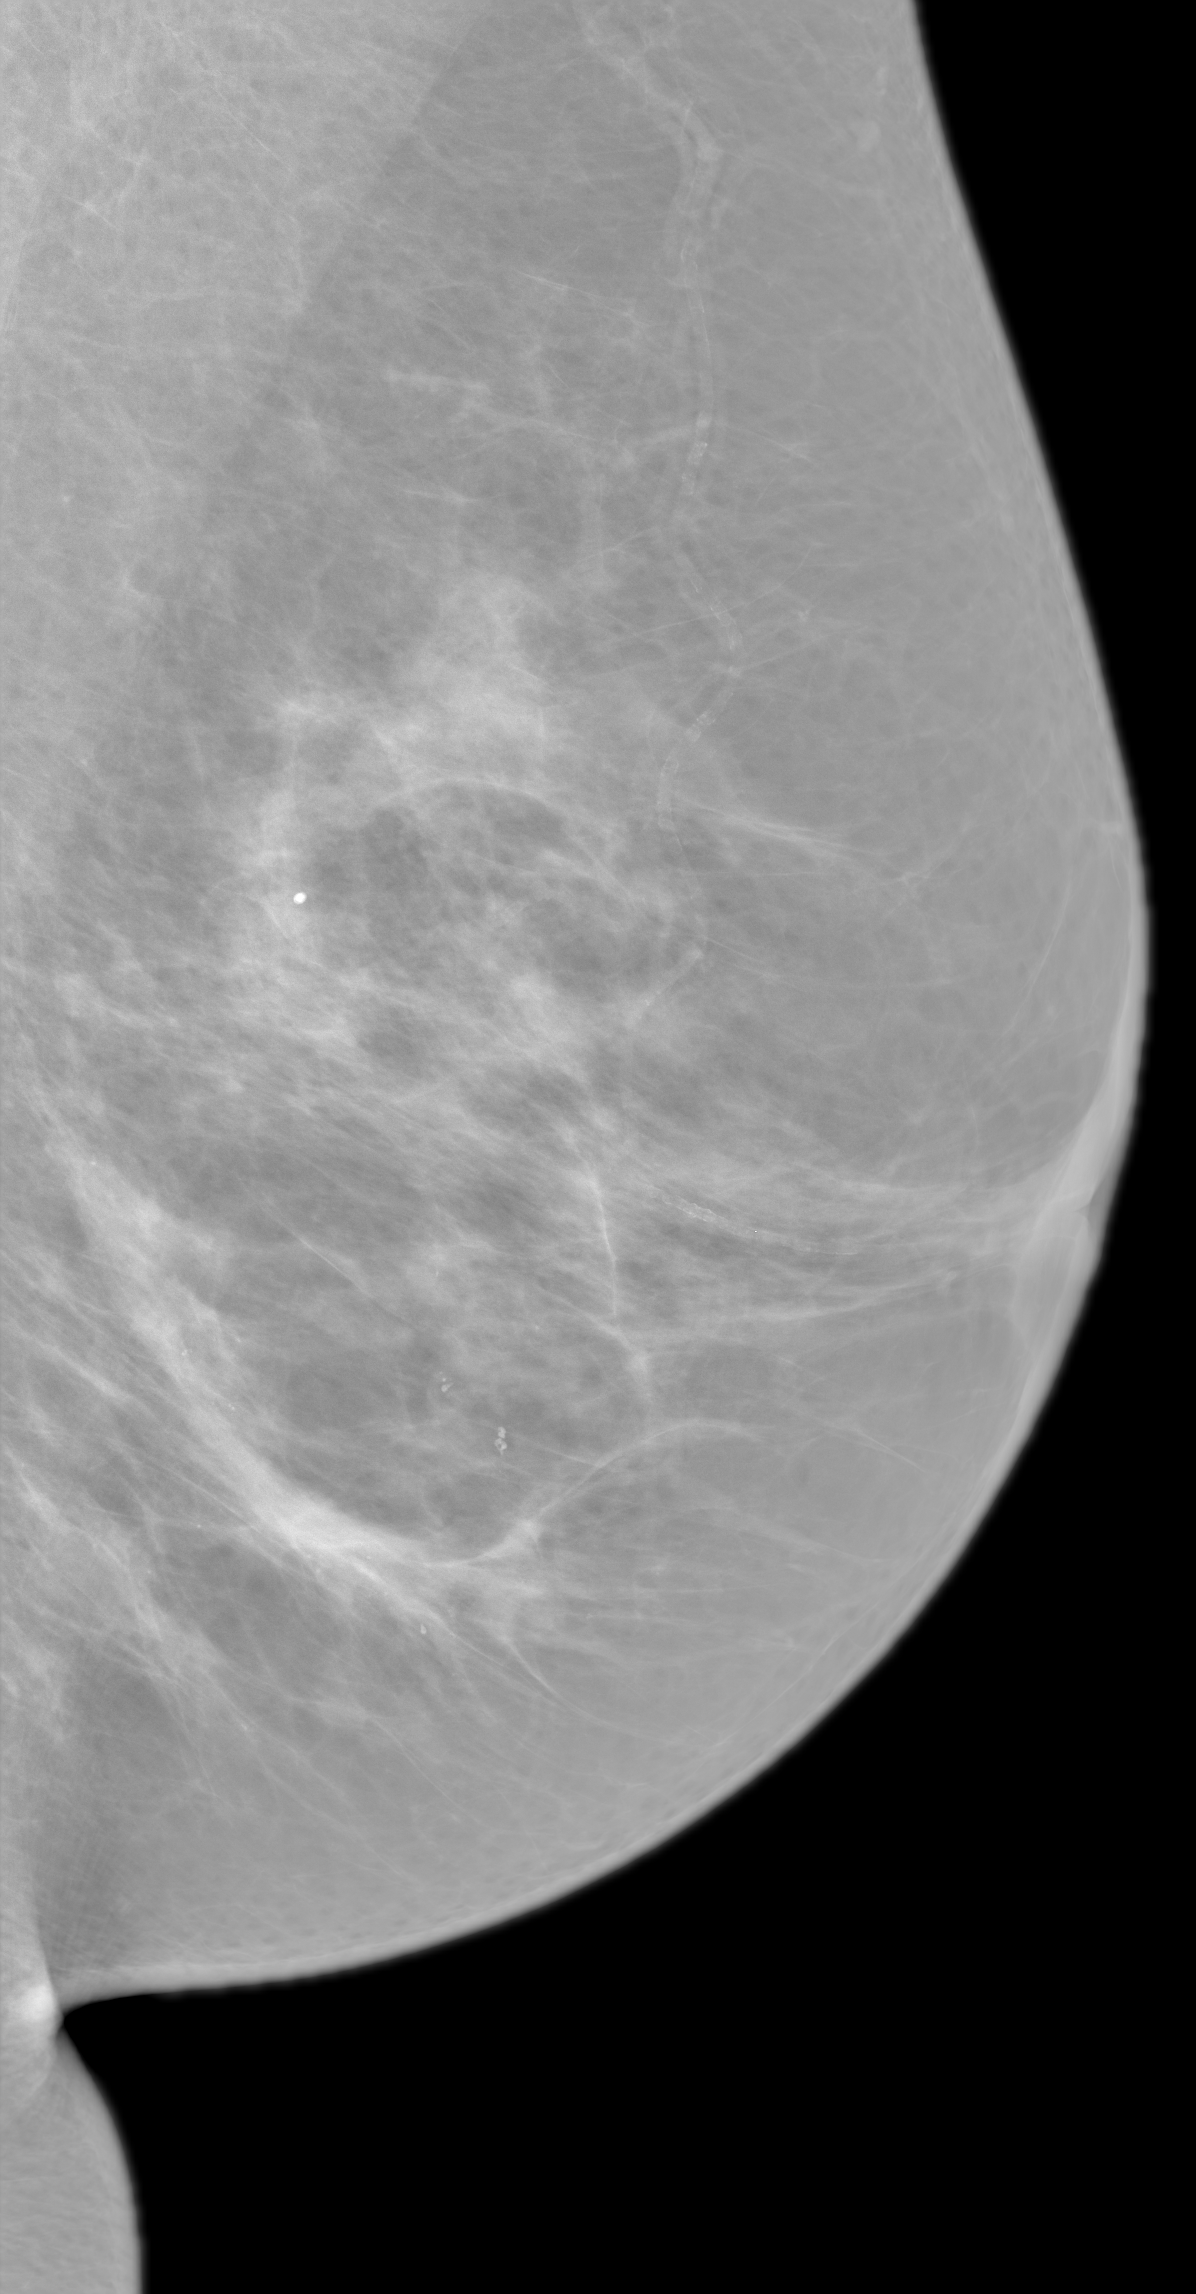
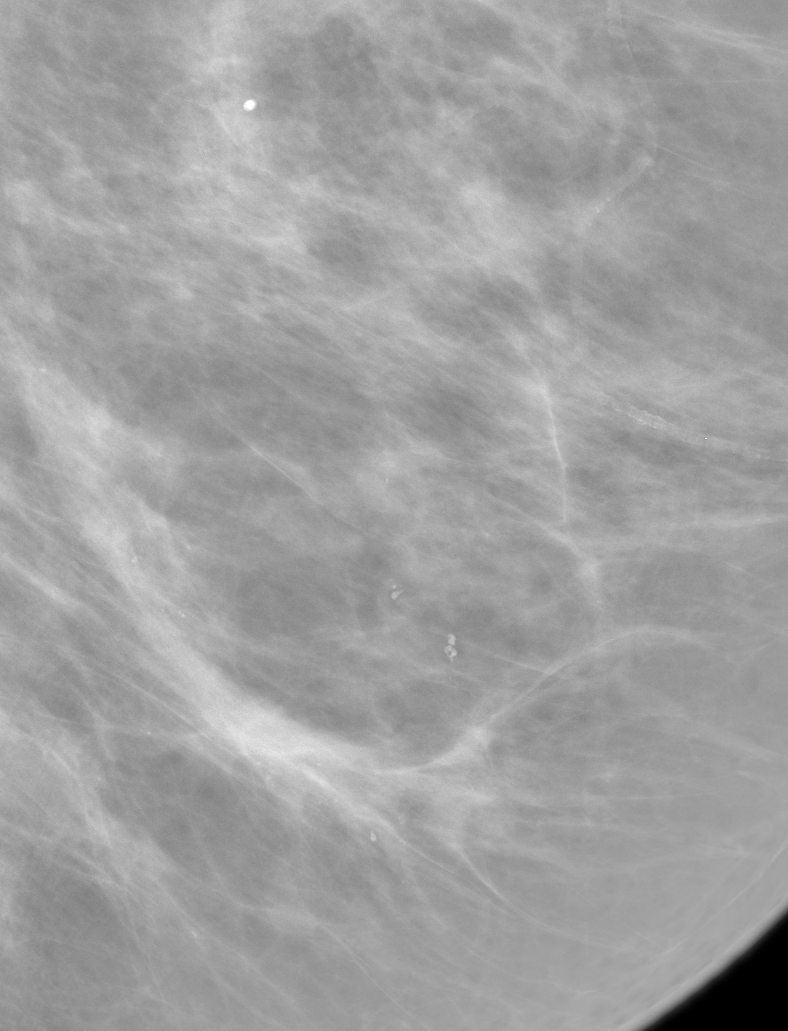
Mediolateral oblique (MLO) view, left breast, digital mammogram.
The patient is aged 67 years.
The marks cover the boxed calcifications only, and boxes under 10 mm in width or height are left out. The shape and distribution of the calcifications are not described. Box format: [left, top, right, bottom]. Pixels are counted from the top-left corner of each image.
Microcalcifications are marked in image 1 (one box): [151, 1348, 546, 1658].
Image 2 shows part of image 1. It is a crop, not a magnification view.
Within this crop (image 2) the box around the marked calcifications lies at [101, 555, 496, 865].